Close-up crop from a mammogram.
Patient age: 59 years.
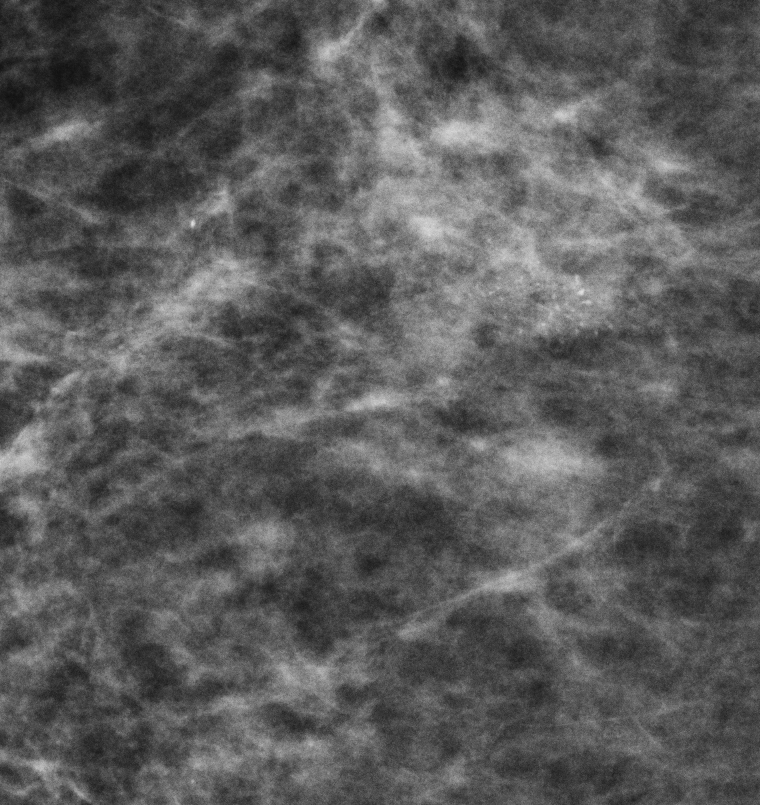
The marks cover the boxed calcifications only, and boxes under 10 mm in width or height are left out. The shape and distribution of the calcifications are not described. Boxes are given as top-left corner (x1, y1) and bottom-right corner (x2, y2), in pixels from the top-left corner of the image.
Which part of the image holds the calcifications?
Microcalcifications are marked (one box): (x1=359, y1=180, x2=657, y2=383).